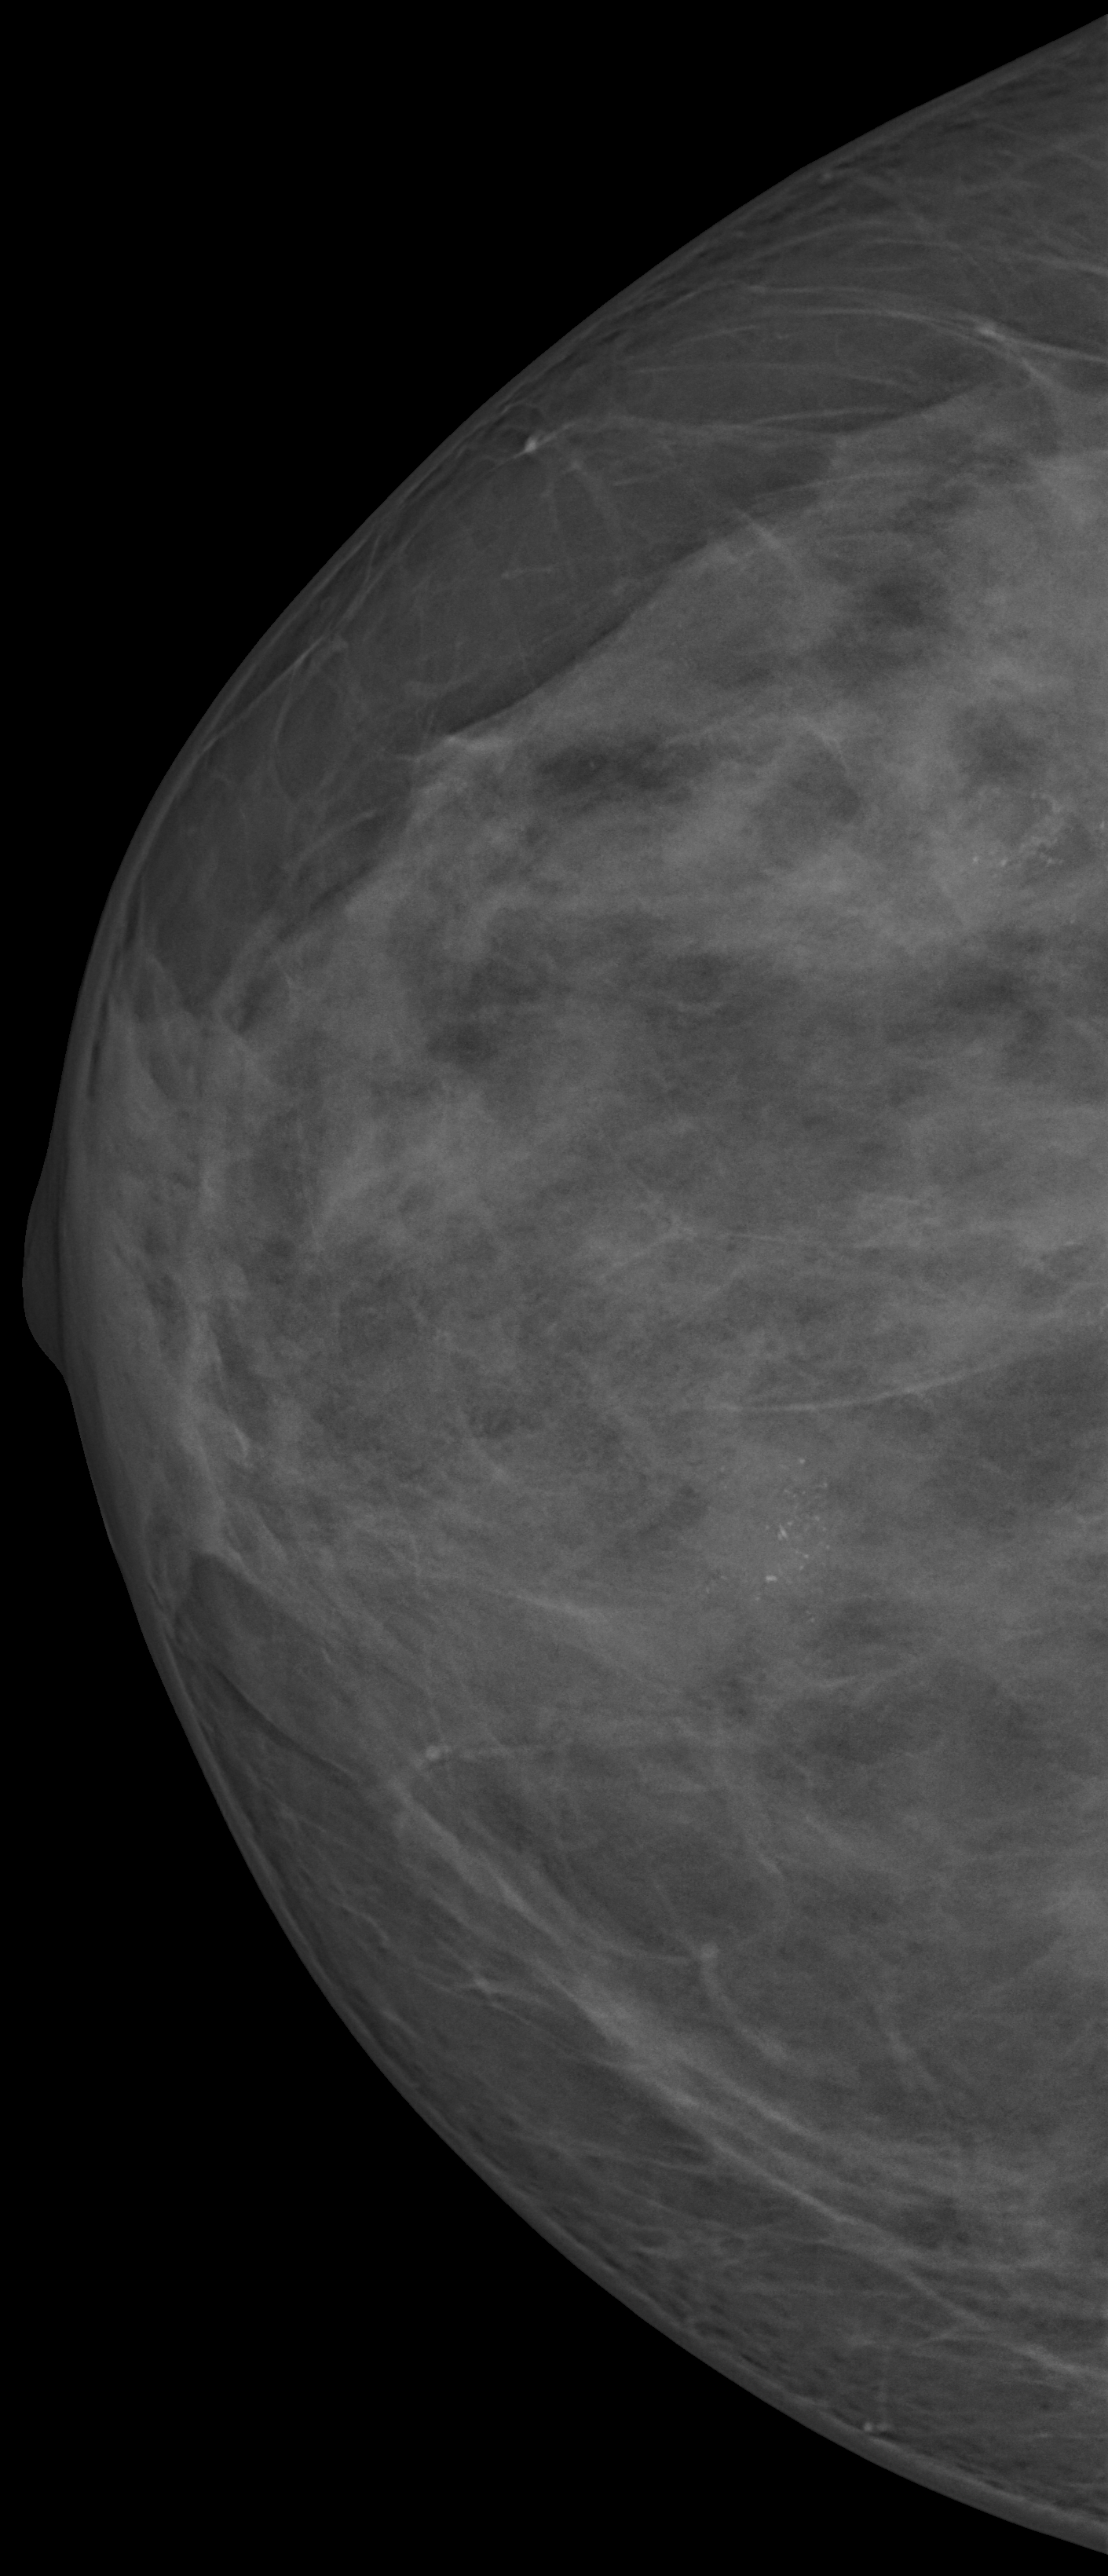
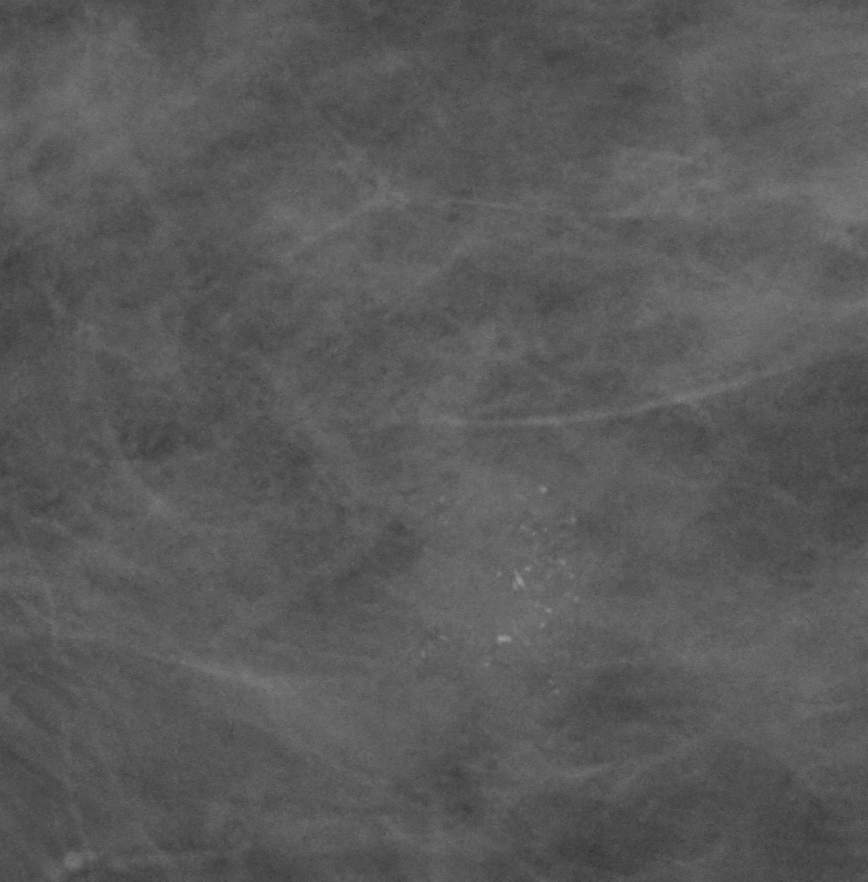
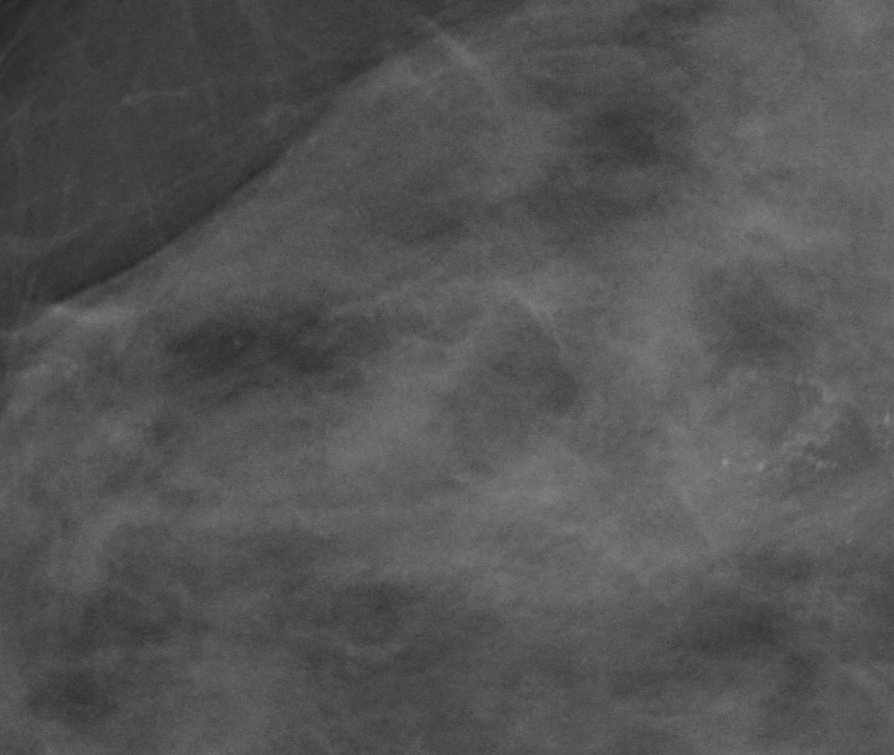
This is the CC view of the right breast.
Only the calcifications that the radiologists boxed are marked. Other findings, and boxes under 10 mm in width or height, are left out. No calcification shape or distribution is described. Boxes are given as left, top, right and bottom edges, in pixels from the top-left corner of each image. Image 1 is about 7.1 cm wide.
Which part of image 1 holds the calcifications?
Marked in image 1: calcifications, at {"left": 697, "top": 1428, "right": 867, "bottom": 1669} and {"left": 905, "top": 768, "right": 1106, "bottom": 973}.
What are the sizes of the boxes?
Size of the boxes: about 11 x 15 mm and 13 x 13 mm (width x height).
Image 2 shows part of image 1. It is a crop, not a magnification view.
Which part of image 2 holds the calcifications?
Calcifications are marked in image 2 (one box): {"left": 410, "top": 447, "right": 626, "bottom": 754}.
Image 2 contains the first of the boxes listed for image 1.
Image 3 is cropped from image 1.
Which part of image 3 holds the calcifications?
Within this crop (image 3) the box around the marked calcifications lies at {"left": 635, "top": 346, "right": 892, "bottom": 607}.
Image 3 contains the second of the boxes listed for image 1.